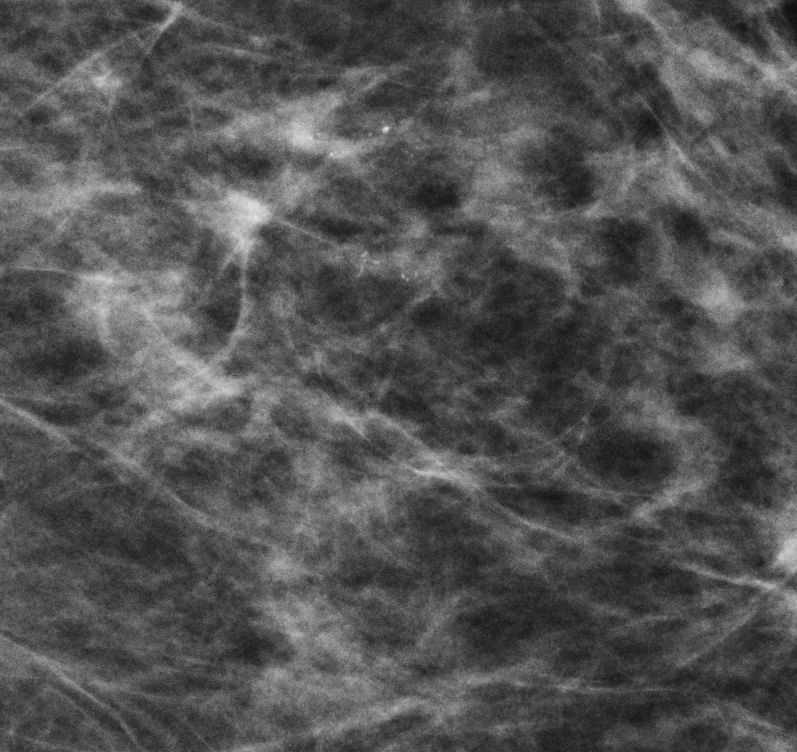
Close-up crop from a mammogram.
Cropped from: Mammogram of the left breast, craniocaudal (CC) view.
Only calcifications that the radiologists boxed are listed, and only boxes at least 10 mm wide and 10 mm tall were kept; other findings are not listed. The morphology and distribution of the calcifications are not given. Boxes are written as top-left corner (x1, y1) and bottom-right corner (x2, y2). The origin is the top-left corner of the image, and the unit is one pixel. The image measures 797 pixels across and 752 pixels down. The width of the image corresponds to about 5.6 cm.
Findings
Calcifications are marked (one box): (x1=291, y1=100, x2=471, y2=300).
The box measures about 13 x 14 mm (width x height).